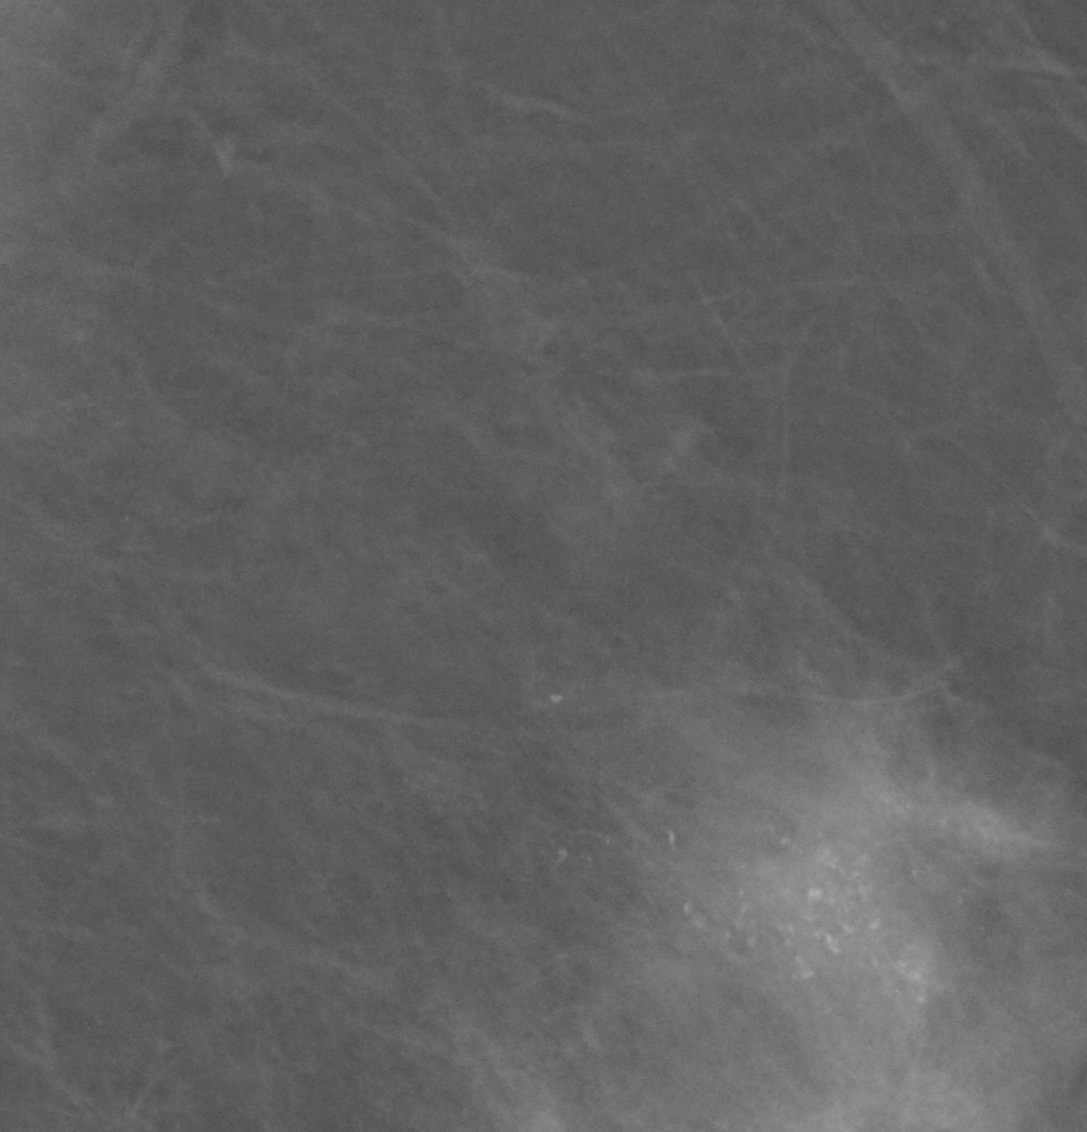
This image is cropped from a mammogram.
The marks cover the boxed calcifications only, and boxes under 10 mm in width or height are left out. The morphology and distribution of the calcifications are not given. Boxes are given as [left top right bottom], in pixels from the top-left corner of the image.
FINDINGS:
The radiologists marked microcalcifications: [663 773 951 1018].